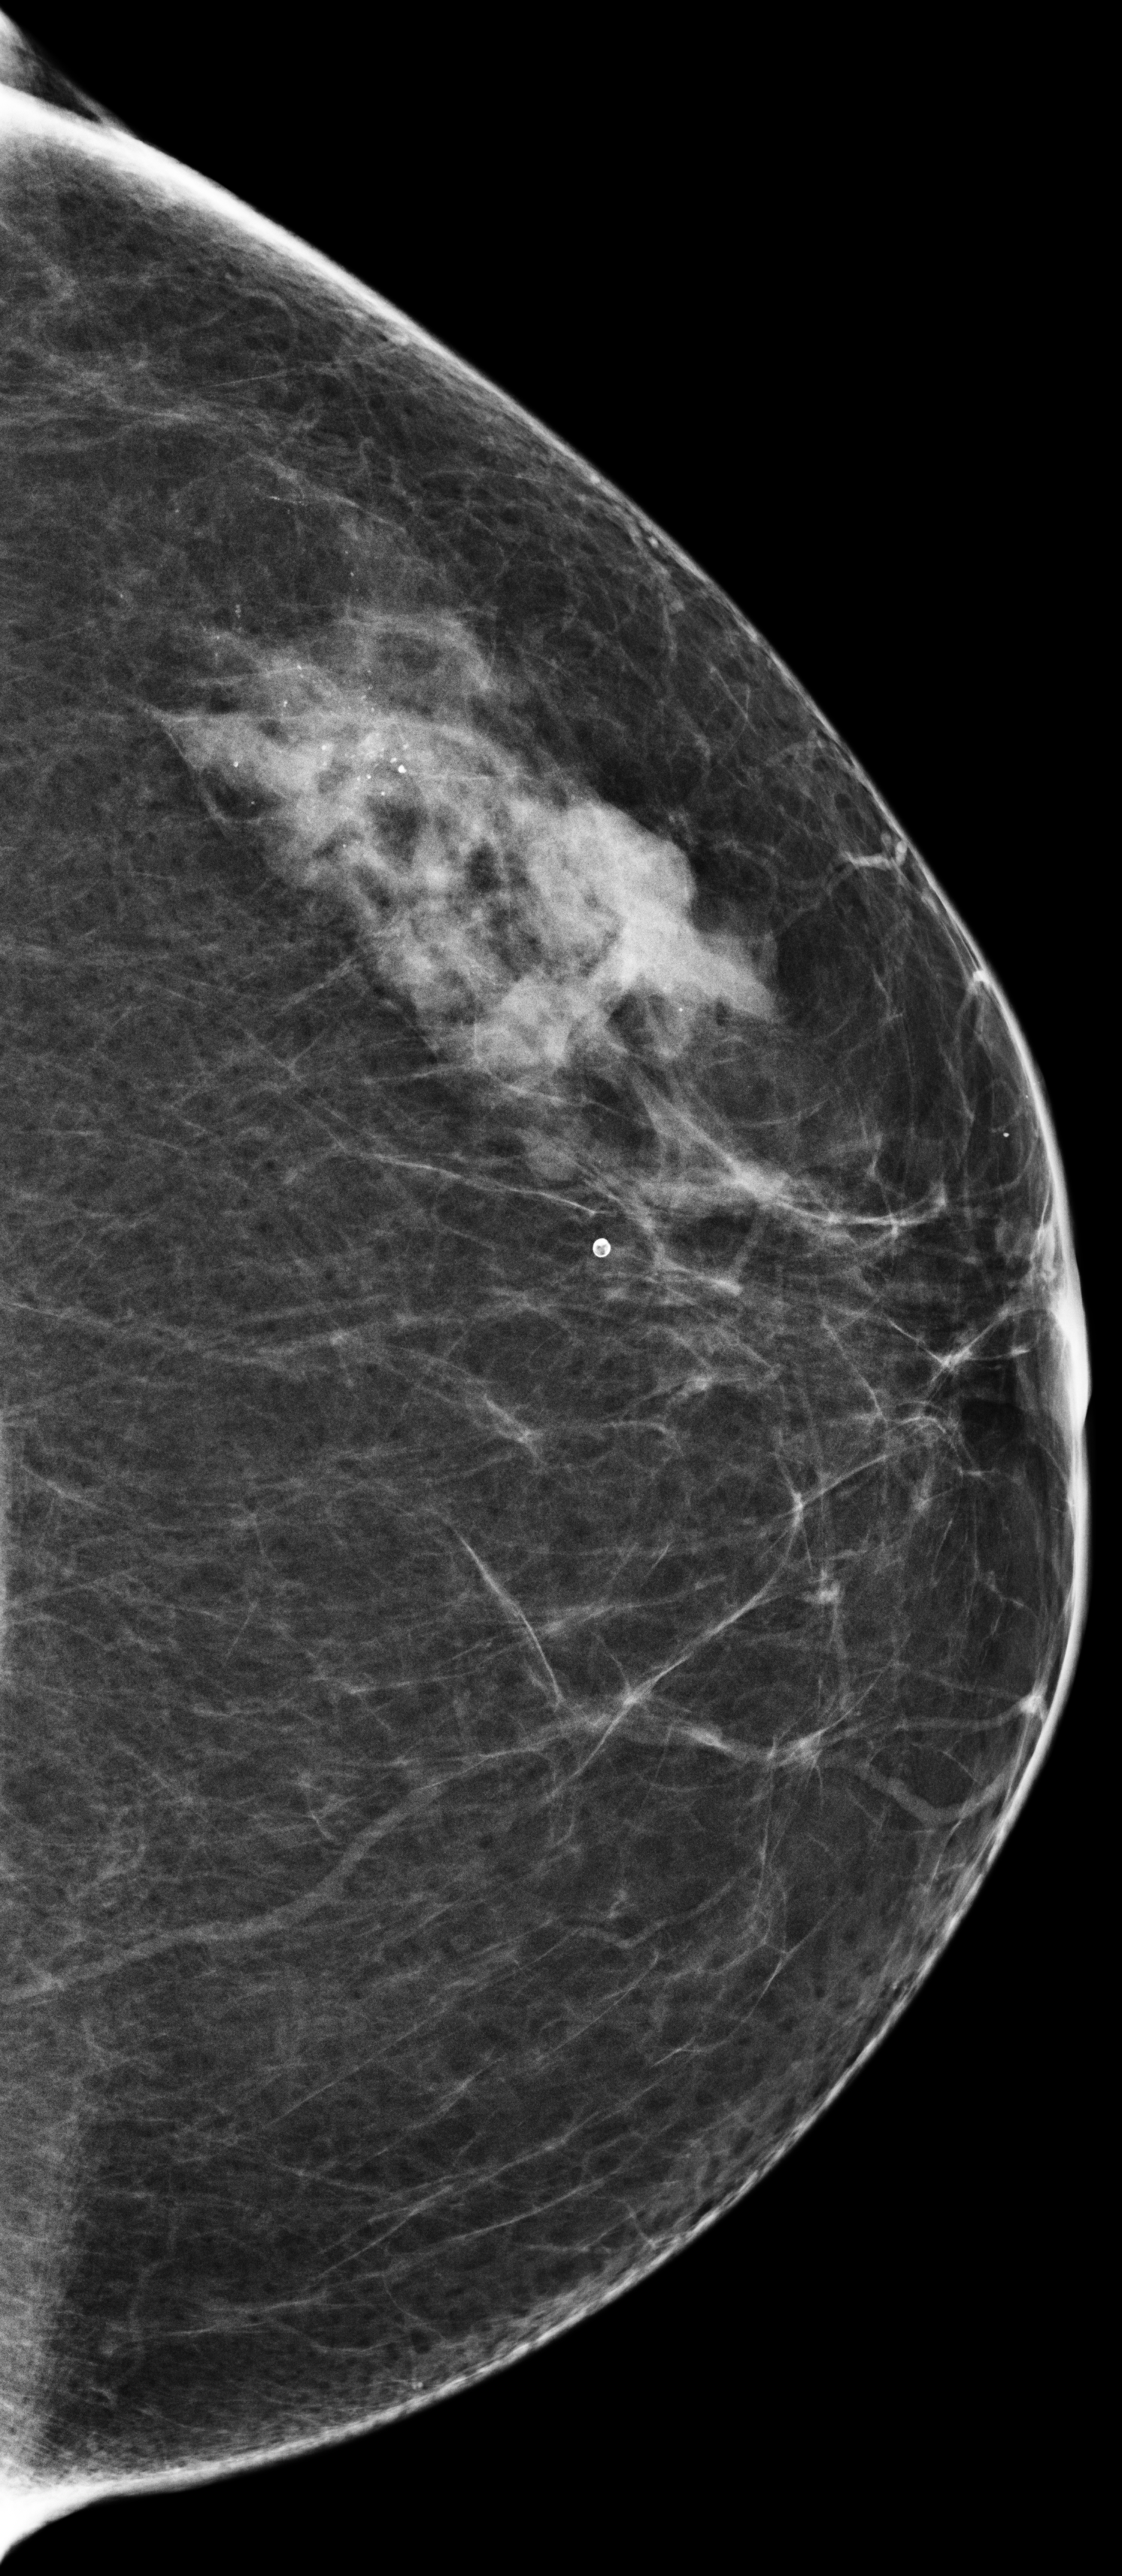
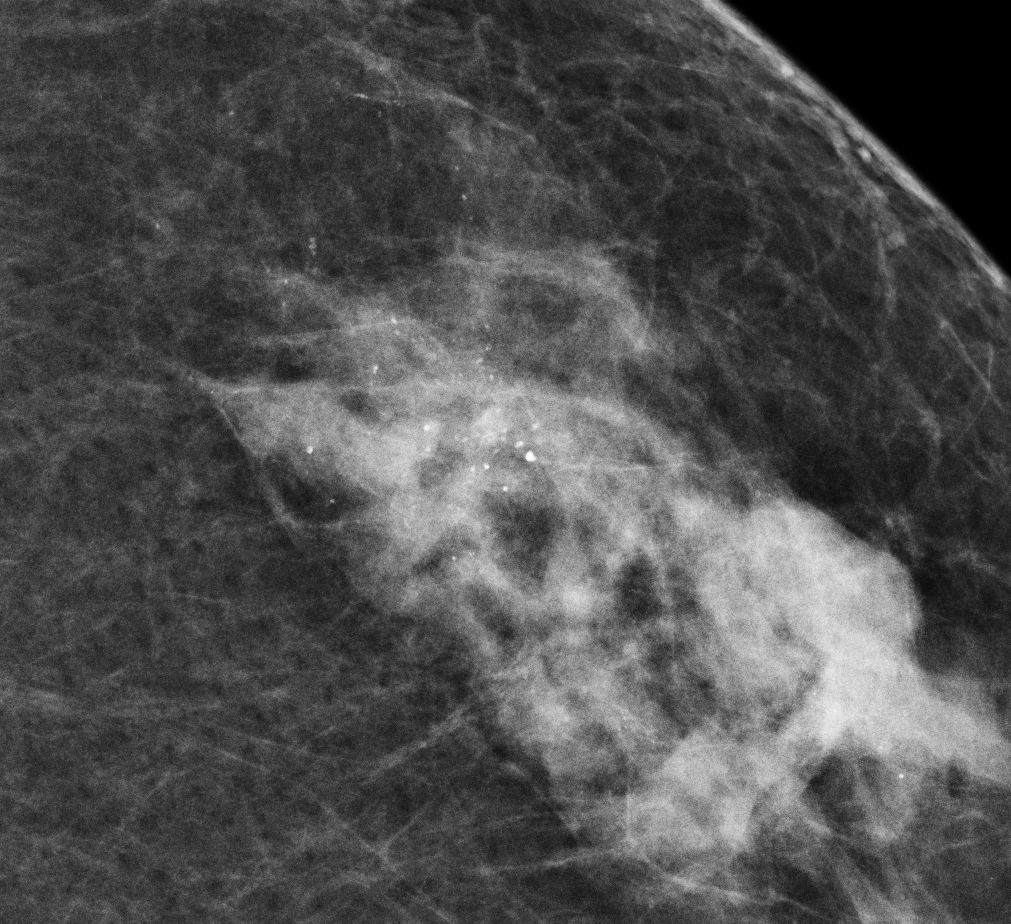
Craniocaudal (CC) view, left breast, digital mammogram.
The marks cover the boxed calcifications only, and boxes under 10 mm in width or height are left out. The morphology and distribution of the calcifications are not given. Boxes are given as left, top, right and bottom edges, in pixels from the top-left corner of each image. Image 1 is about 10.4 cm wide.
Marked calcifications in image 1: {"left": 154, "top": 457, "right": 459, "bottom": 867}
Box size (width x height): about 28 x 38 mm
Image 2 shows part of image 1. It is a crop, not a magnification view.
Marked calcifications in image 2: {"left": 201, "top": 42, "right": 607, "bottom": 586}